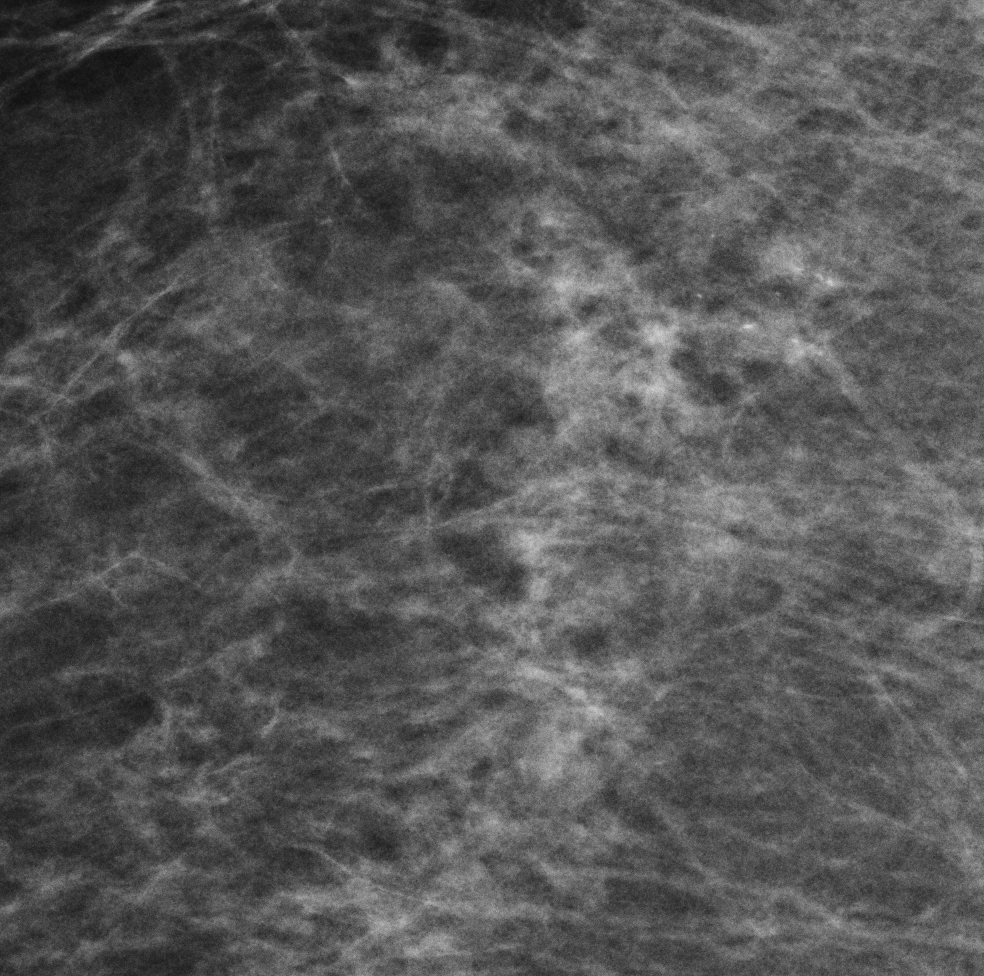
This image is cropped from a mammogram.
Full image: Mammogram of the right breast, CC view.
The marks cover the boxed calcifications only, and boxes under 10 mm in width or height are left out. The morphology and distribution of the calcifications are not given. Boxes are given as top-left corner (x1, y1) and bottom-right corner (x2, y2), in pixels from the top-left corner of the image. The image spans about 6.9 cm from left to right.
The radiologists marked calcifications: (x1=707, y1=180, x2=864, y2=404).
Size of the box: about 11 x 16 mm (width x height).